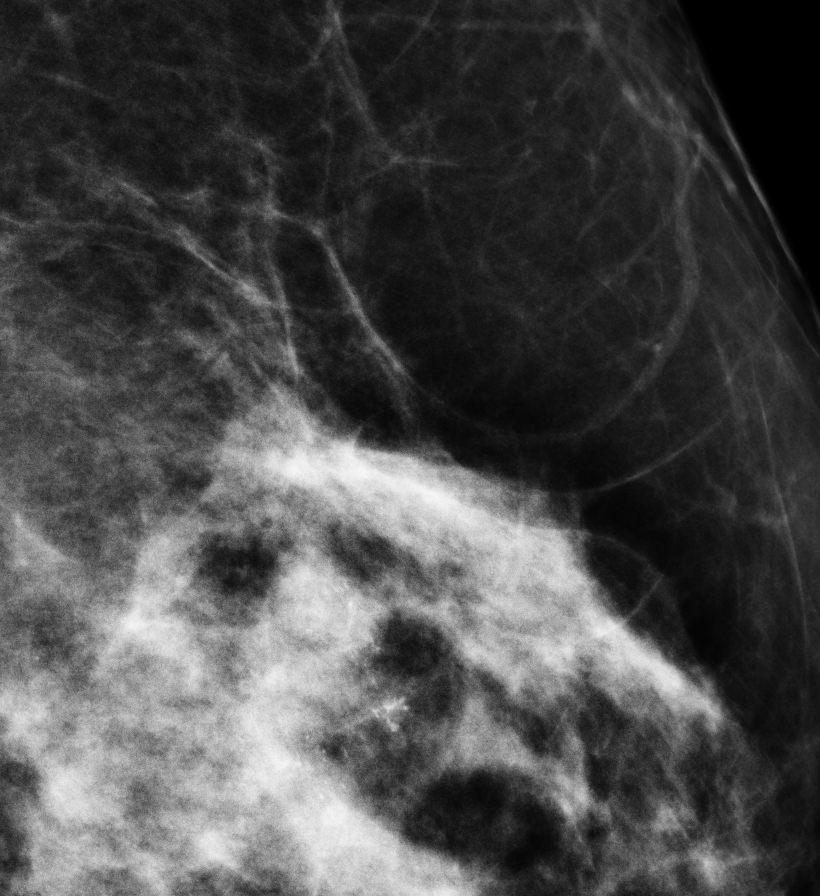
Cropped detail of a digital mammogram.
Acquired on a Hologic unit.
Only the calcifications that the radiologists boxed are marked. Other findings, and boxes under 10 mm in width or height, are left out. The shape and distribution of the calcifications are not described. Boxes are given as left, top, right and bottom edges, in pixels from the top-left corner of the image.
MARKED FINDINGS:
Microcalcifications are marked (one box): {"left": 219, "top": 628, "right": 420, "bottom": 856}.